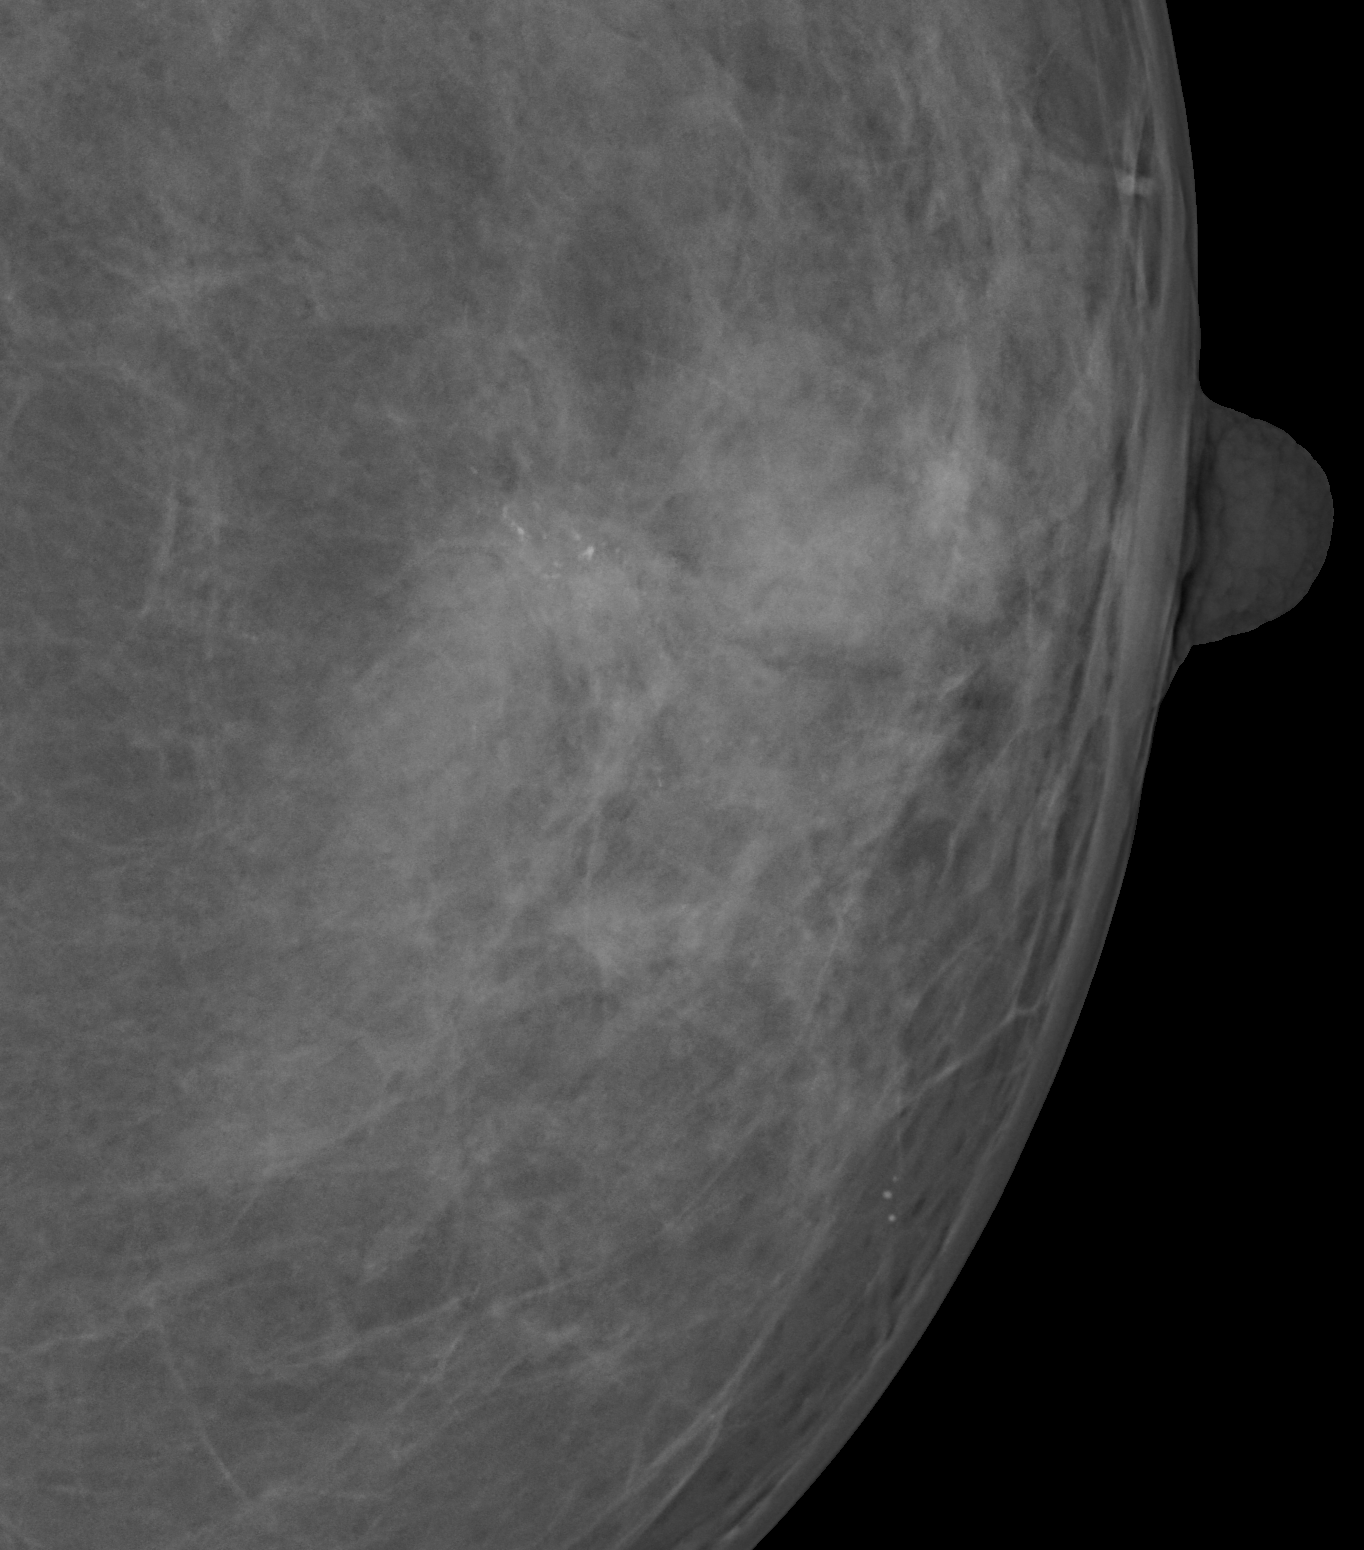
This image is cropped from a mammogram.
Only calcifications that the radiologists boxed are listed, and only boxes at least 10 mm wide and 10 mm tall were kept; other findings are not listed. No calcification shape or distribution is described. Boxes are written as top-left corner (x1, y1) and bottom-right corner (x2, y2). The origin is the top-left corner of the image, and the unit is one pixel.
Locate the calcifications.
In the image, one box marks calcifications, at {"x1": 439, "y1": 443, "x2": 934, "y2": 916}.